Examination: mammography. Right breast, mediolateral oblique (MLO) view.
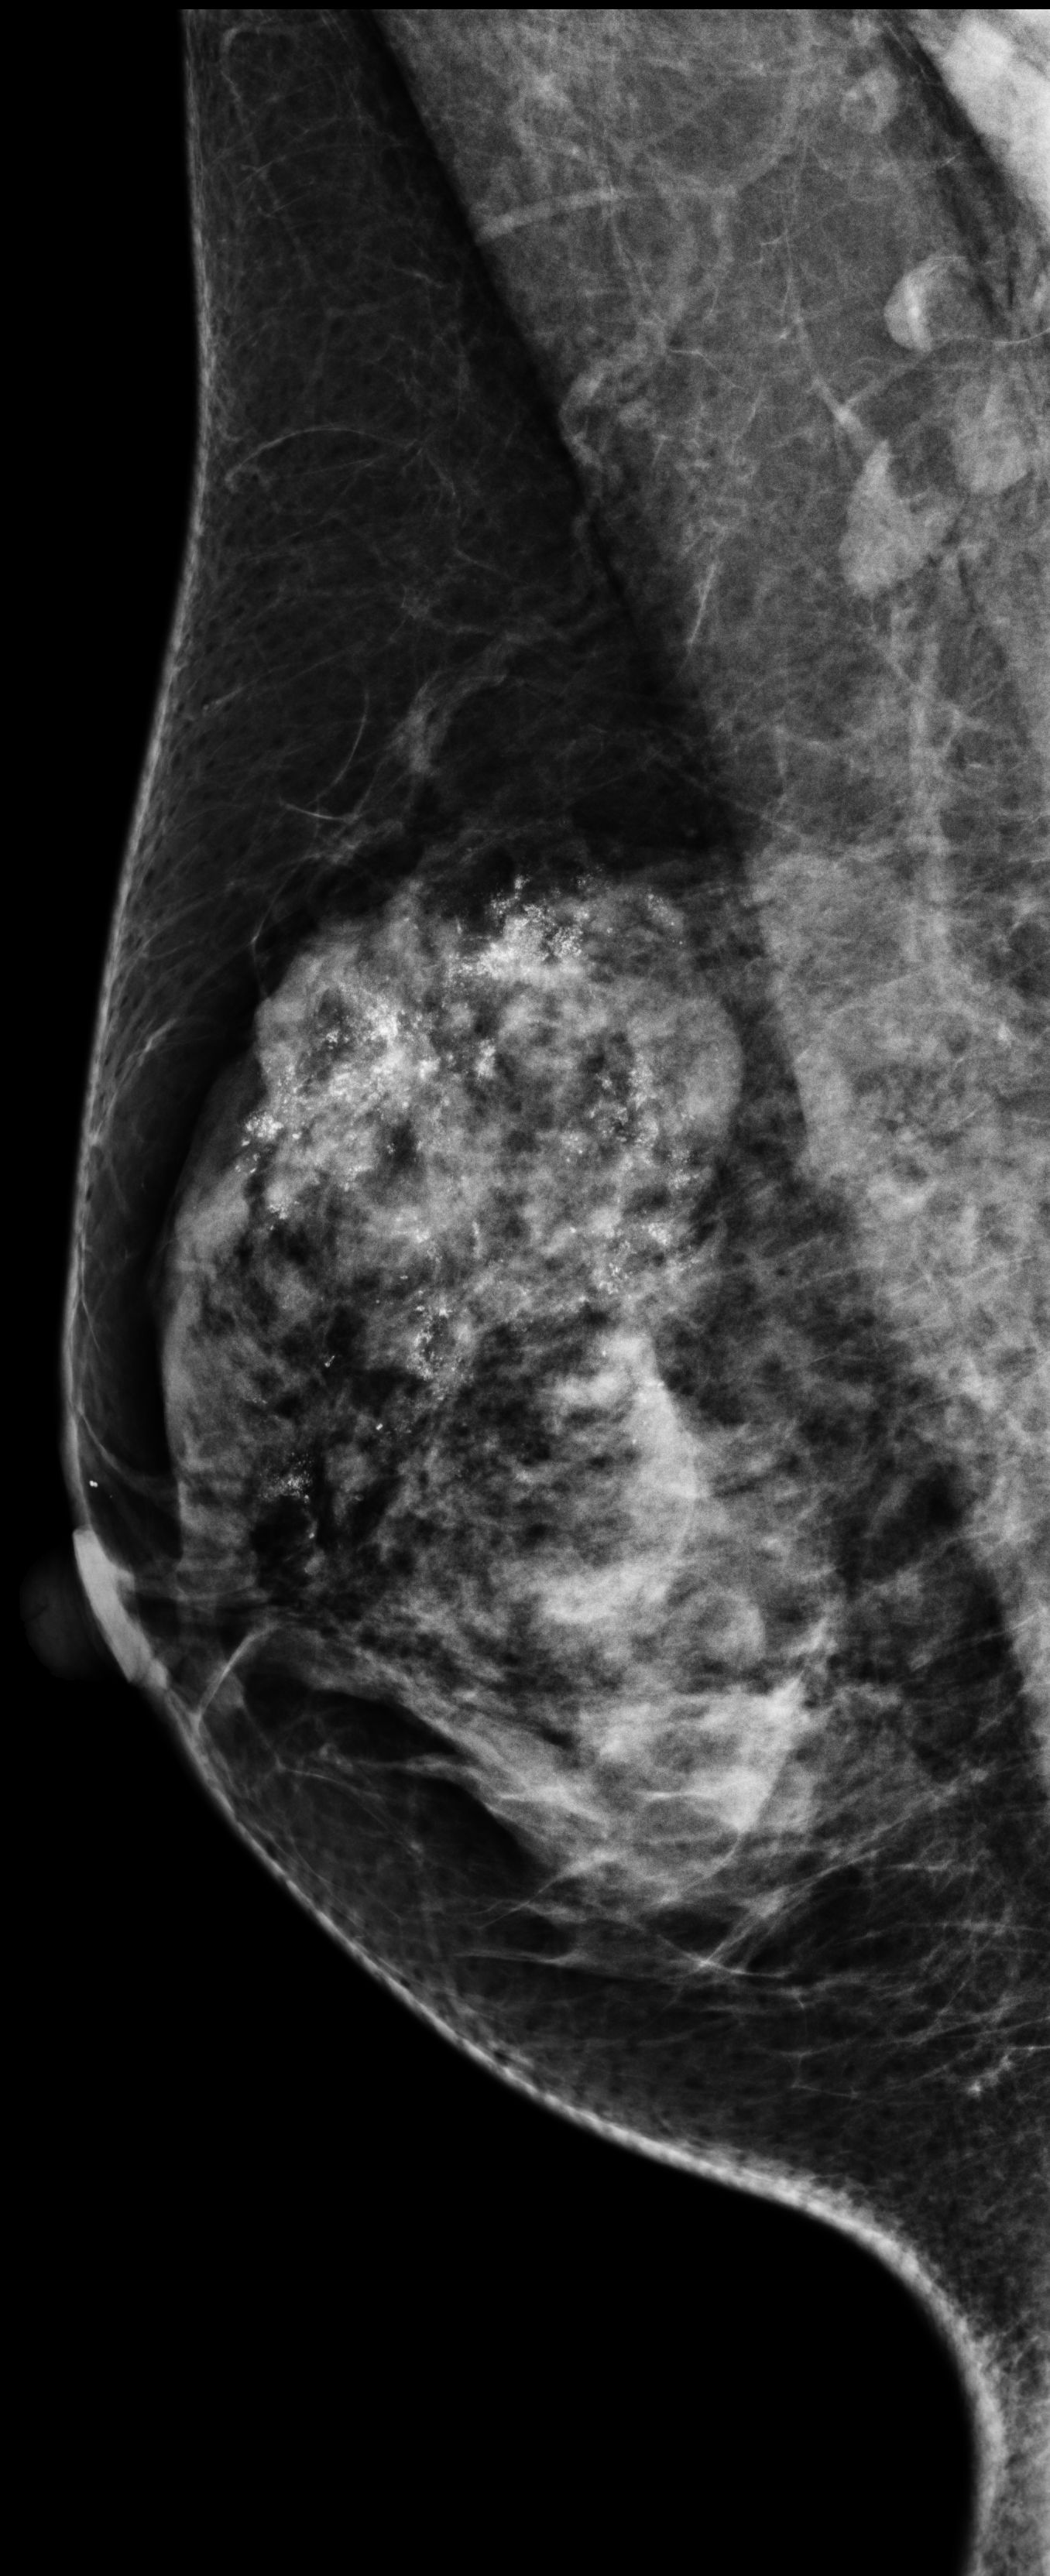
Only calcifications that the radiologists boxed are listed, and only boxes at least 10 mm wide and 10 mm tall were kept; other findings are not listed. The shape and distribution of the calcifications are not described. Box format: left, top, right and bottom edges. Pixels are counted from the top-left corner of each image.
In image 1, one box marks calcifications, at (left=228, top=840, right=770, bottom=1626).
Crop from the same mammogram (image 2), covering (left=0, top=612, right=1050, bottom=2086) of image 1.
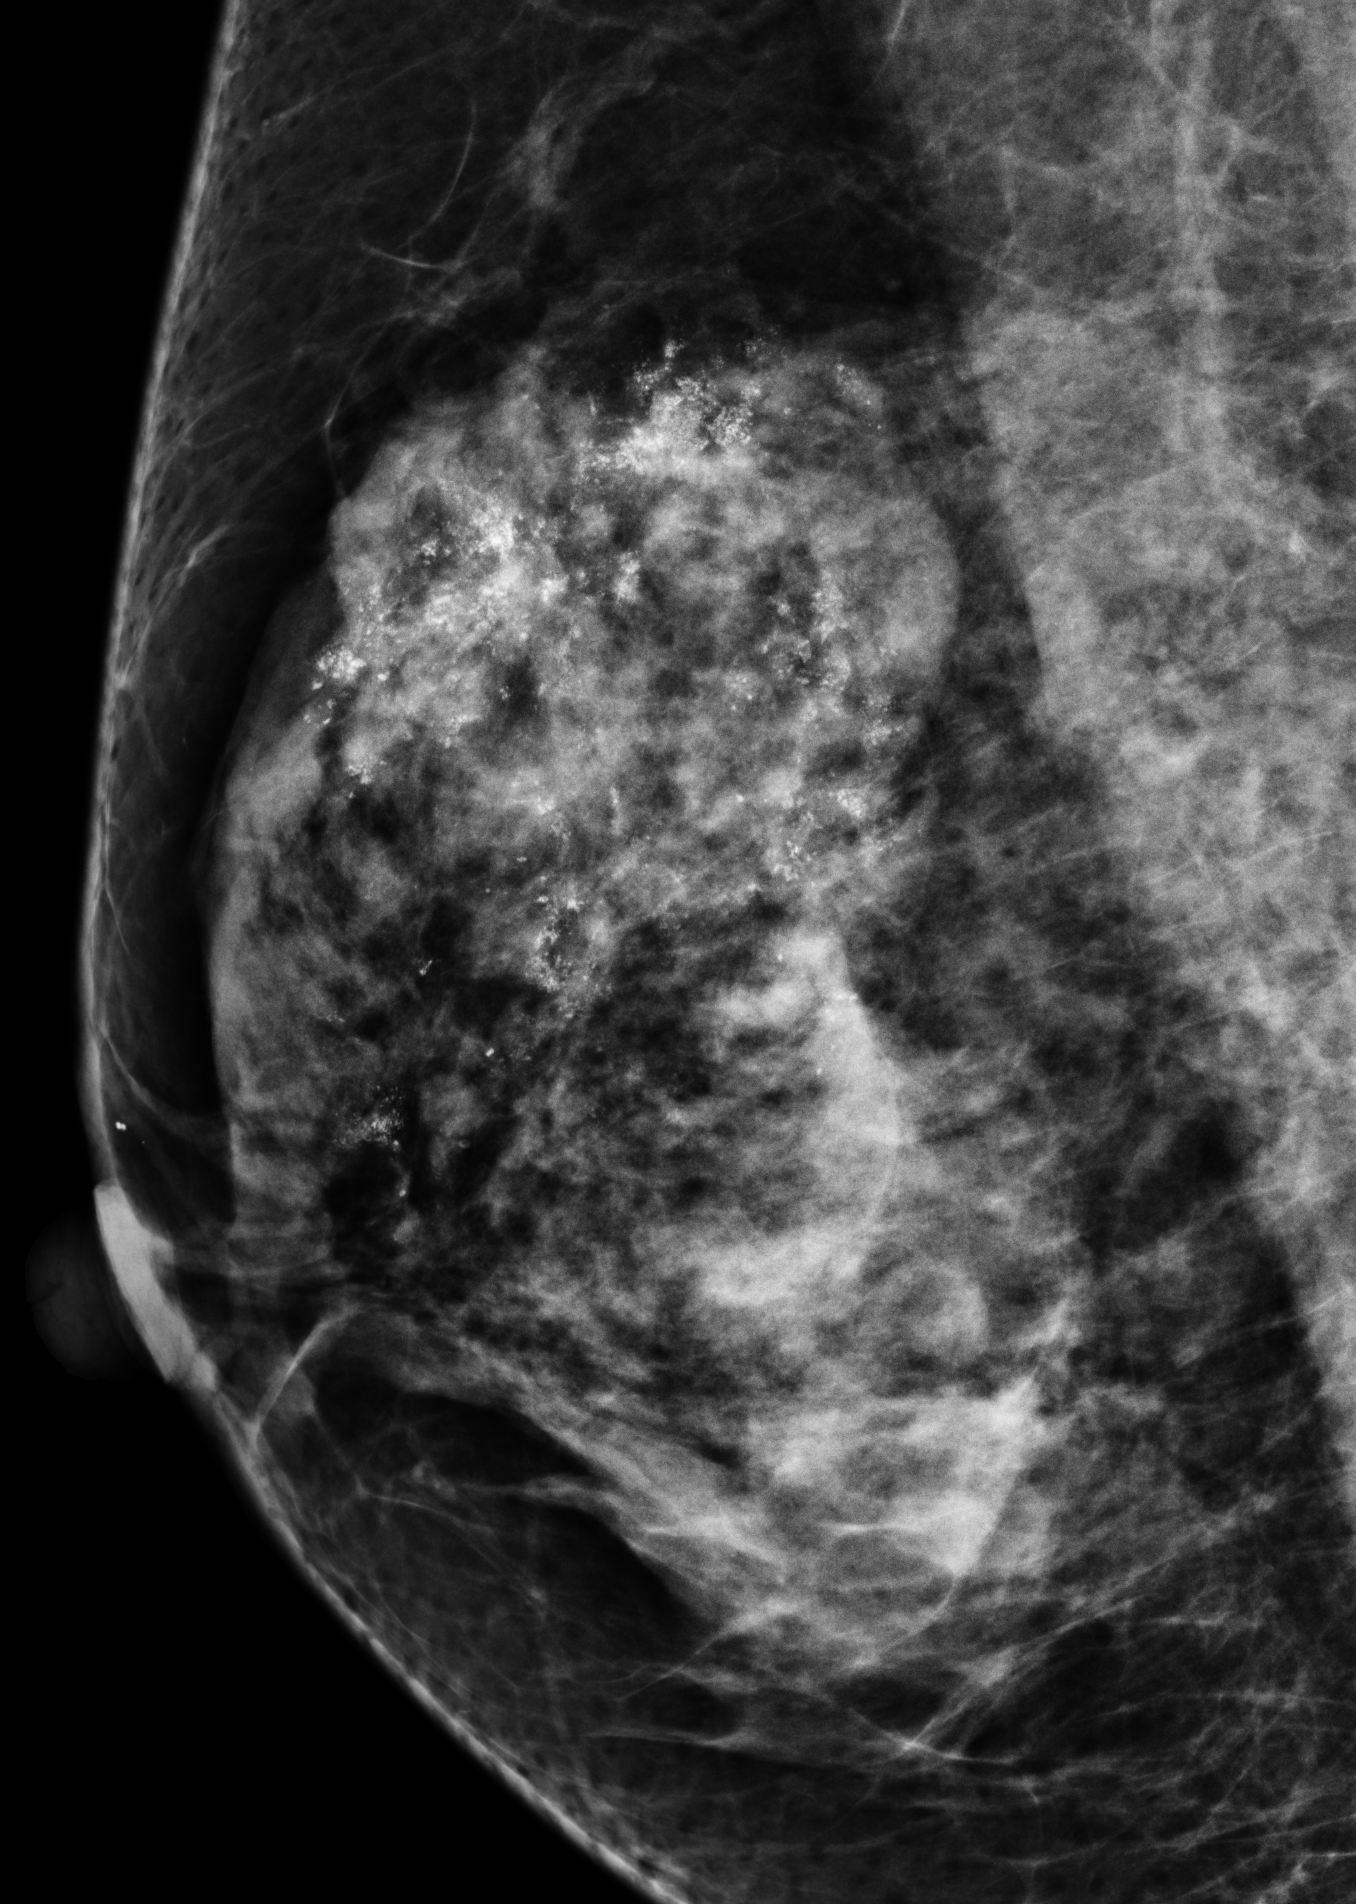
The radiologists marked calcifications in image 2: (left=294, top=294, right=994, bottom=1310).